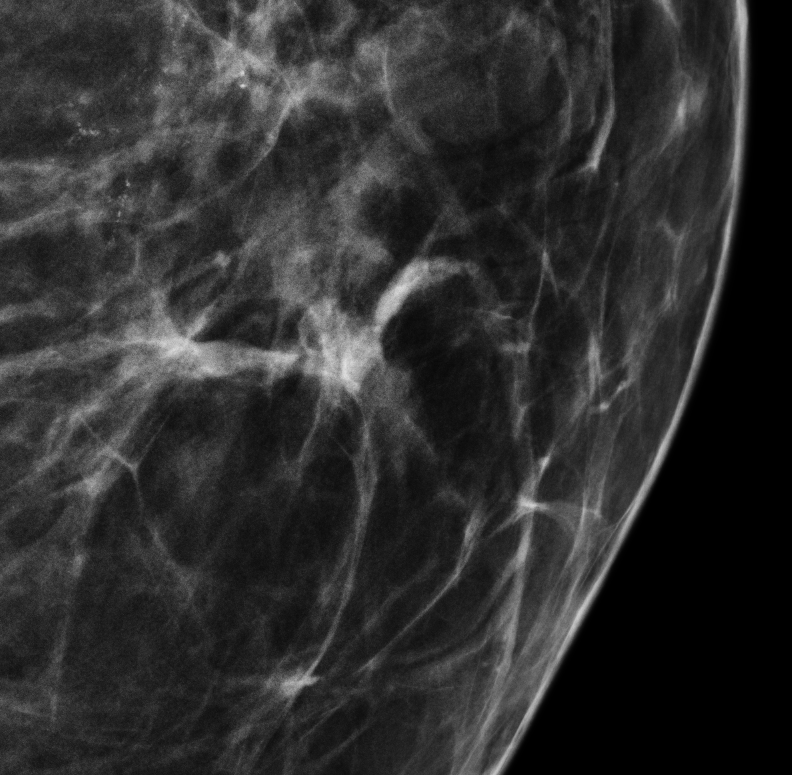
Part of a mammogram, cropped from the full view.
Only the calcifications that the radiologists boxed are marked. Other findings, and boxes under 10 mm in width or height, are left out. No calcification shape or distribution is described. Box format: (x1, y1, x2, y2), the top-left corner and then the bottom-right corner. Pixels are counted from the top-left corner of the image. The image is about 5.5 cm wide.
Marked: microcalcifications, at (49, 52, 296, 217).
The box measures about 17 x 12 mm (width x height).